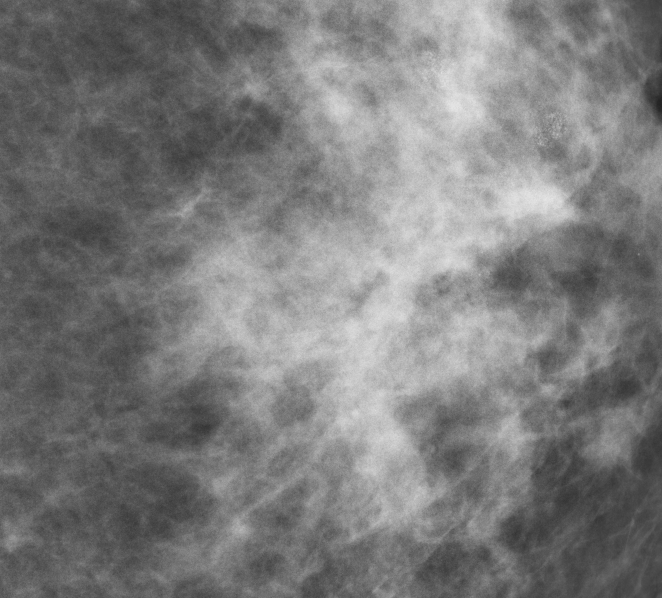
Part of a mammogram, cropped from the full view.
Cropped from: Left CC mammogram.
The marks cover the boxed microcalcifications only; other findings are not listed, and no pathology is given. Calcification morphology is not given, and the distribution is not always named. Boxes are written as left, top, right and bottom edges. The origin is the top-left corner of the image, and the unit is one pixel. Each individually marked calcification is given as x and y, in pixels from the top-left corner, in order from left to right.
Marked microcalcifications: {"left": 400, "top": 27, "right": 585, "bottom": 151}
Number of individually marked calcifications: 7
Positions: {"x": 425, "y": 78}; {"x": 432, "y": 69}; {"x": 441, "y": 73}; {"x": 540, "y": 143}; {"x": 552, "y": 115}; {"x": 557, "y": 134}; {"x": 558, "y": 127}